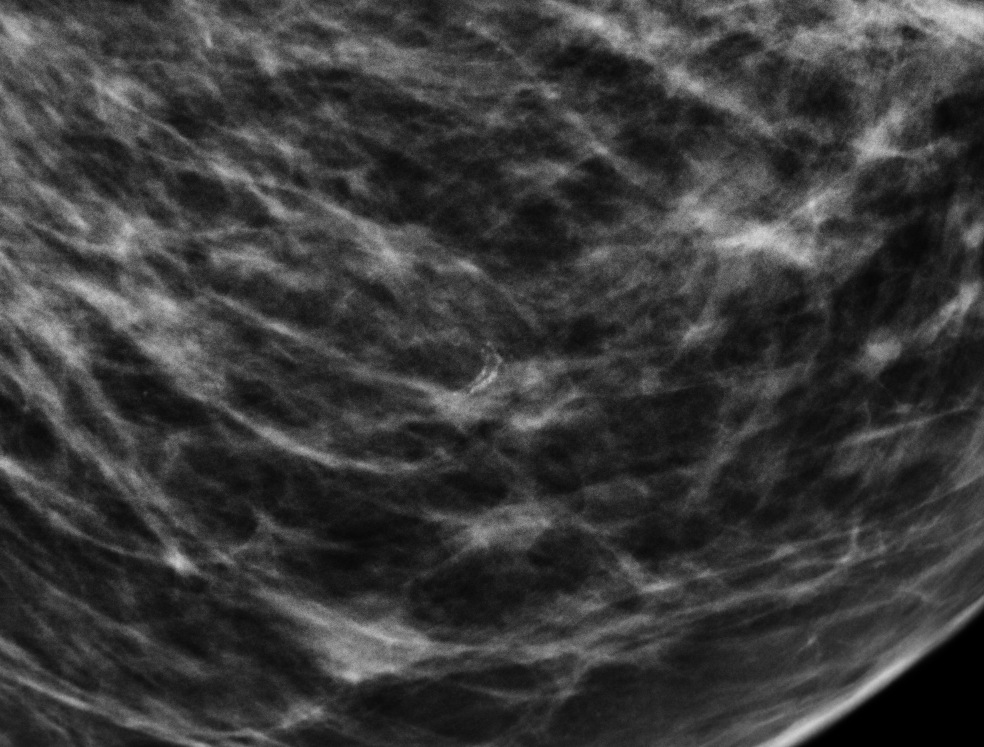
This image is cropped from a mammogram.
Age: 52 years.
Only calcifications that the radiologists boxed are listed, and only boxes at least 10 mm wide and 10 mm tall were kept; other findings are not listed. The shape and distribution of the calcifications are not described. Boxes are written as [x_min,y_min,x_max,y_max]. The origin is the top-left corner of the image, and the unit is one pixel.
Marked microcalcifications: [385,240,622,497]